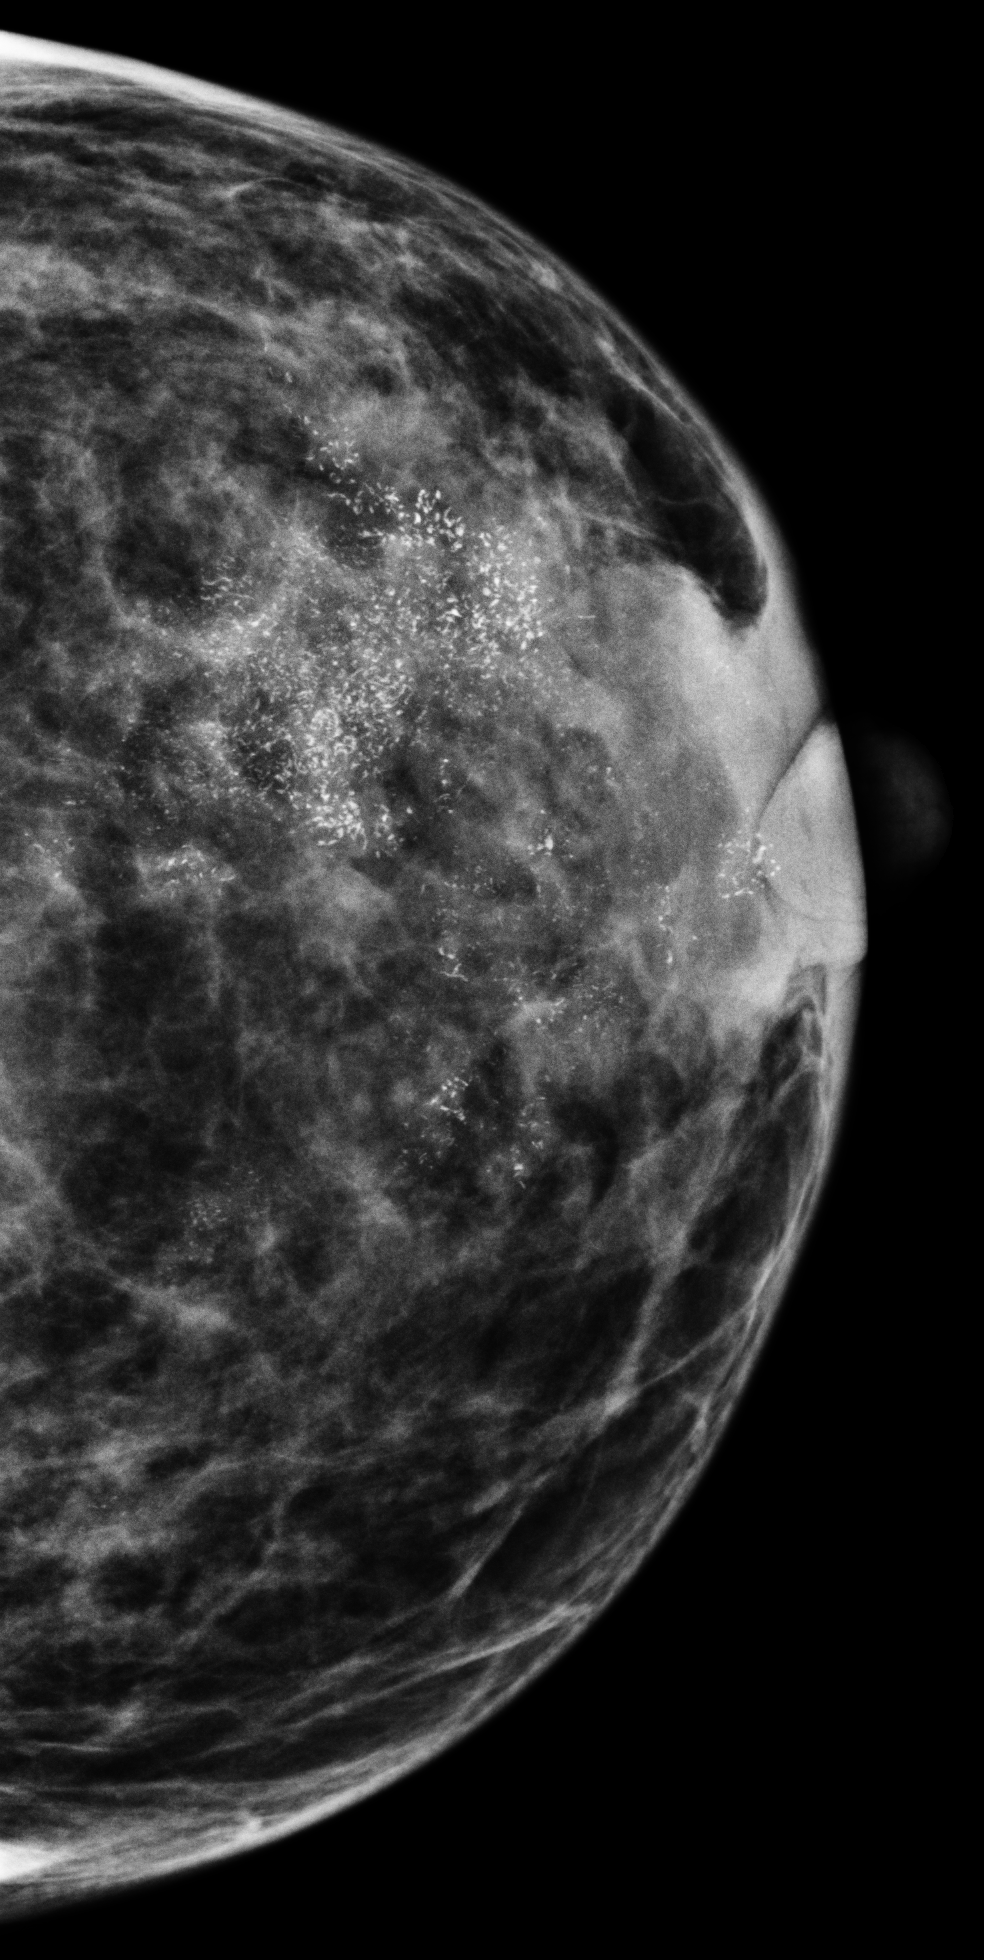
Mammogram of the left breast, craniocaudal (CC) view.
The image comes from a Hologic system.
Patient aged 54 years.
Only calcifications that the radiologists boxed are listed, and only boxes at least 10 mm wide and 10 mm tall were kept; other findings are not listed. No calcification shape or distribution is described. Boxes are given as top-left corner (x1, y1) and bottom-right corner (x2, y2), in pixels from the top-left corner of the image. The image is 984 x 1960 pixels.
{"finding": "calcifications", "boxes": [{"x1": 9, "y1": 347, "x2": 805, "y2": 1270}]}